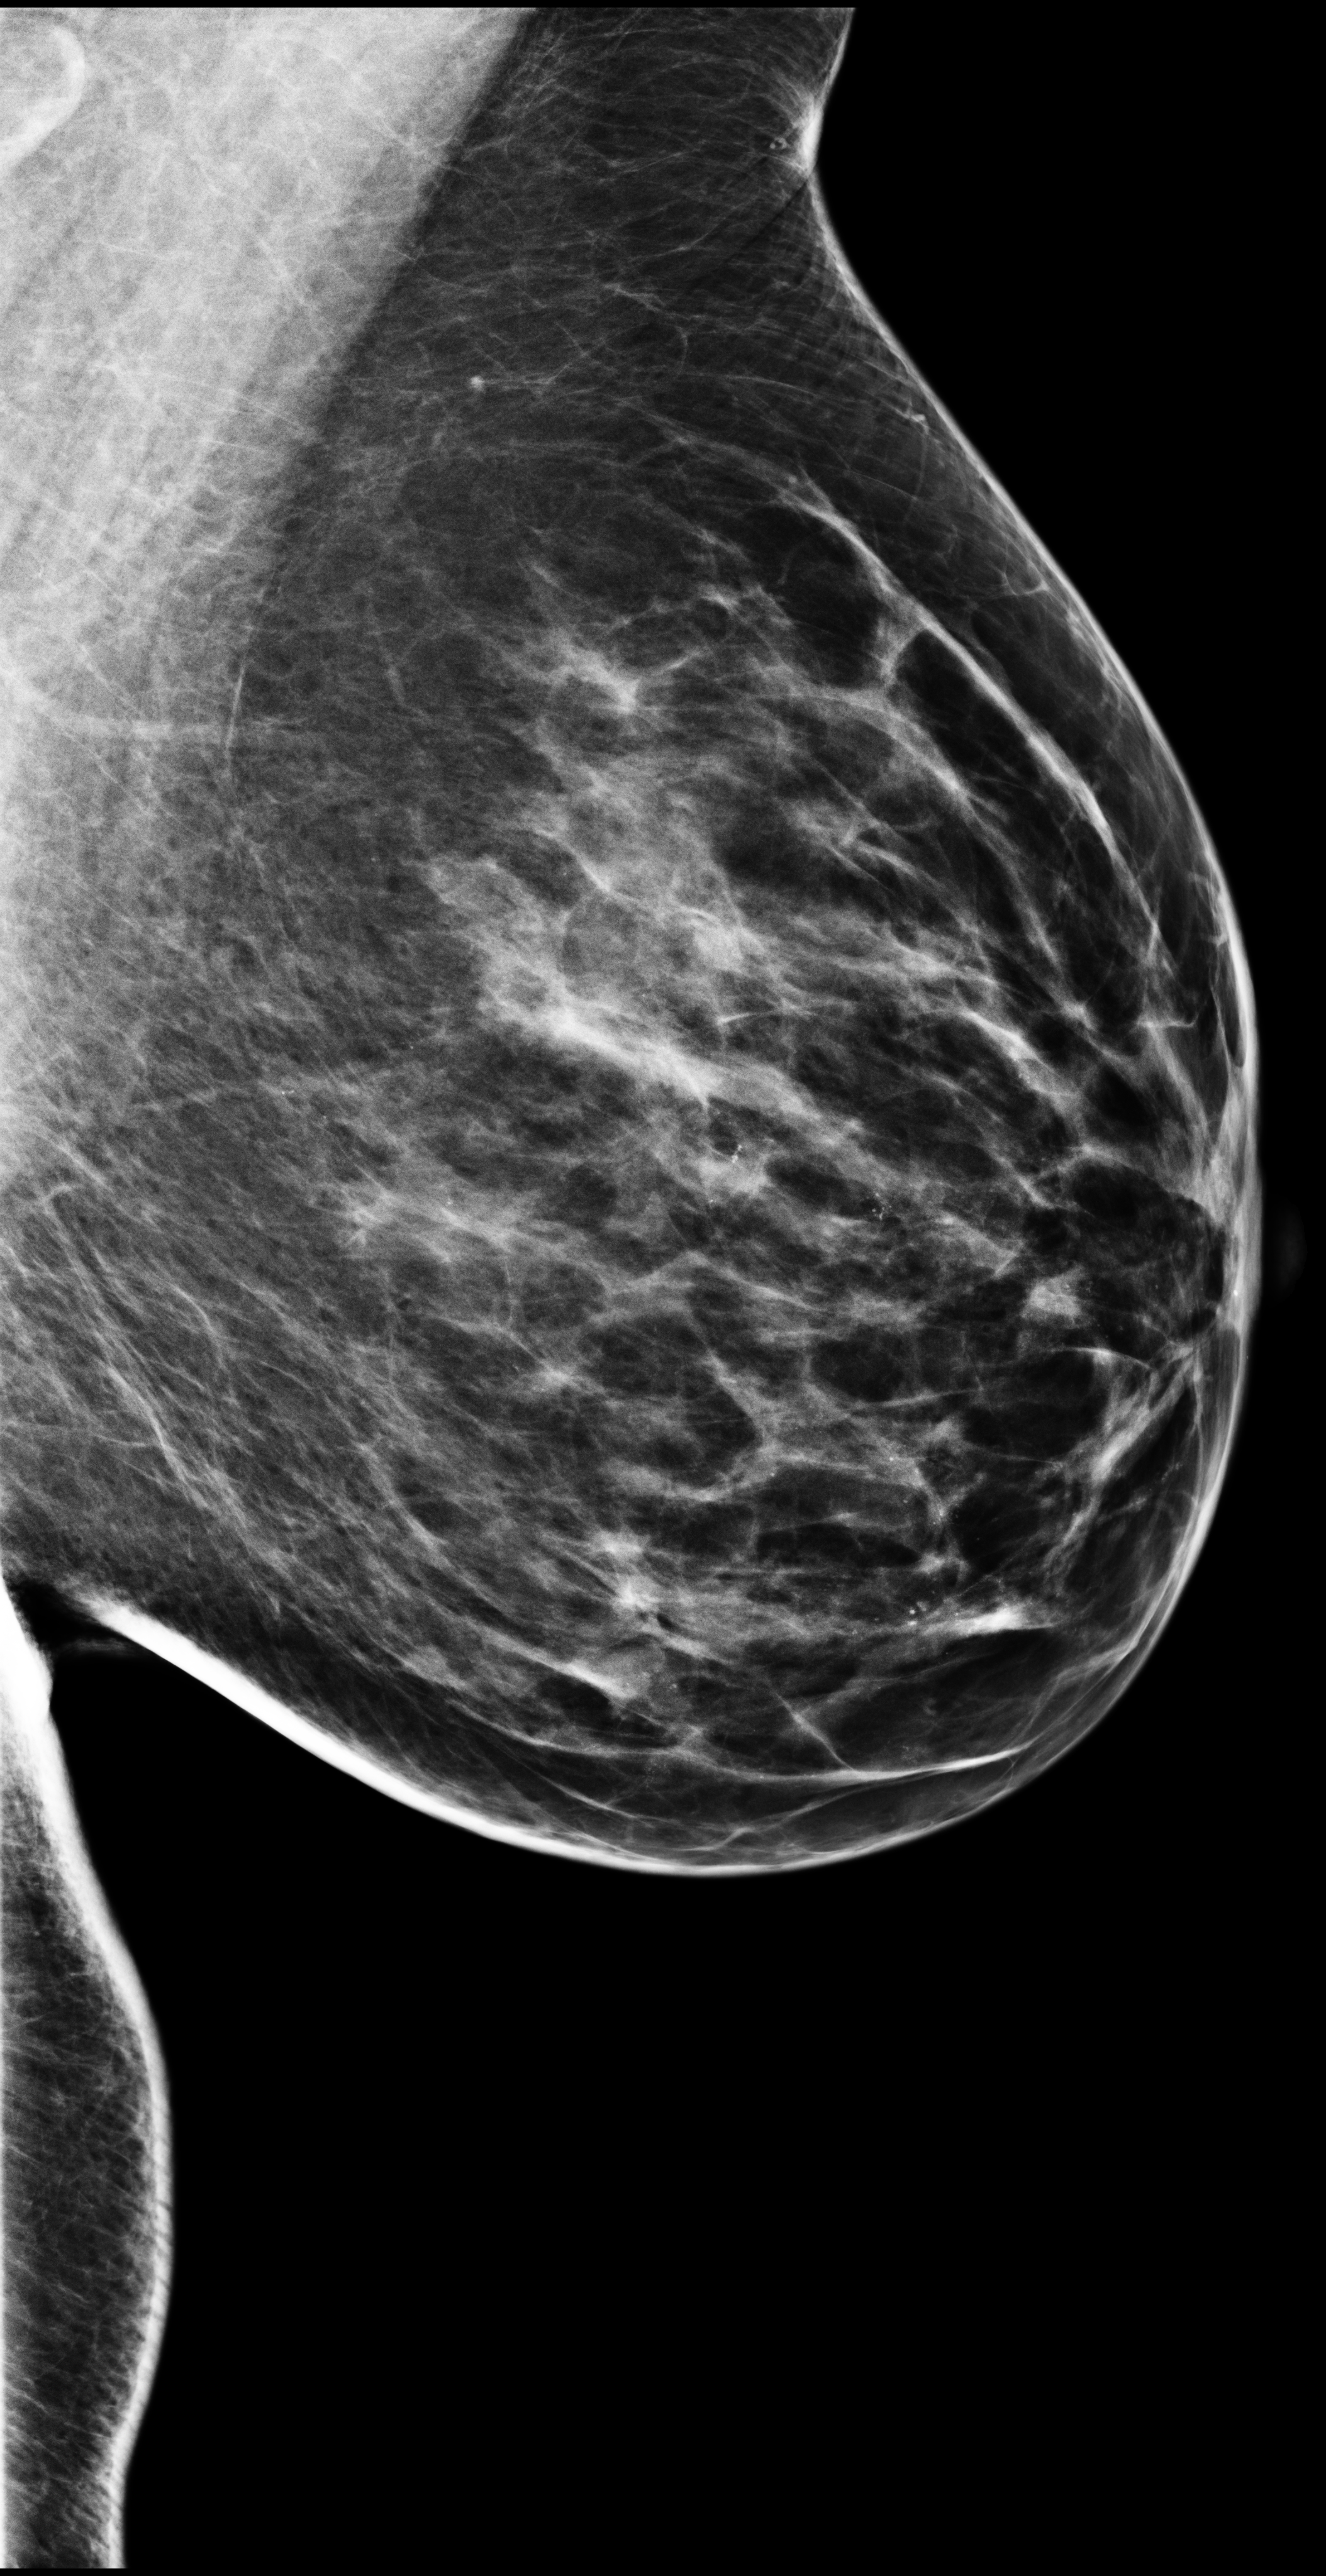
Examination: mammography. Left breast, mediolateral oblique (MLO) view.
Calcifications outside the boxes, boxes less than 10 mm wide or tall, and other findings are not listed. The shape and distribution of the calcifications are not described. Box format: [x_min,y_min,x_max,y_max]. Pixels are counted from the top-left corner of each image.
Marked in image 1: calcifications, at [673,1072,952,1273] and [735,1540,994,1664].
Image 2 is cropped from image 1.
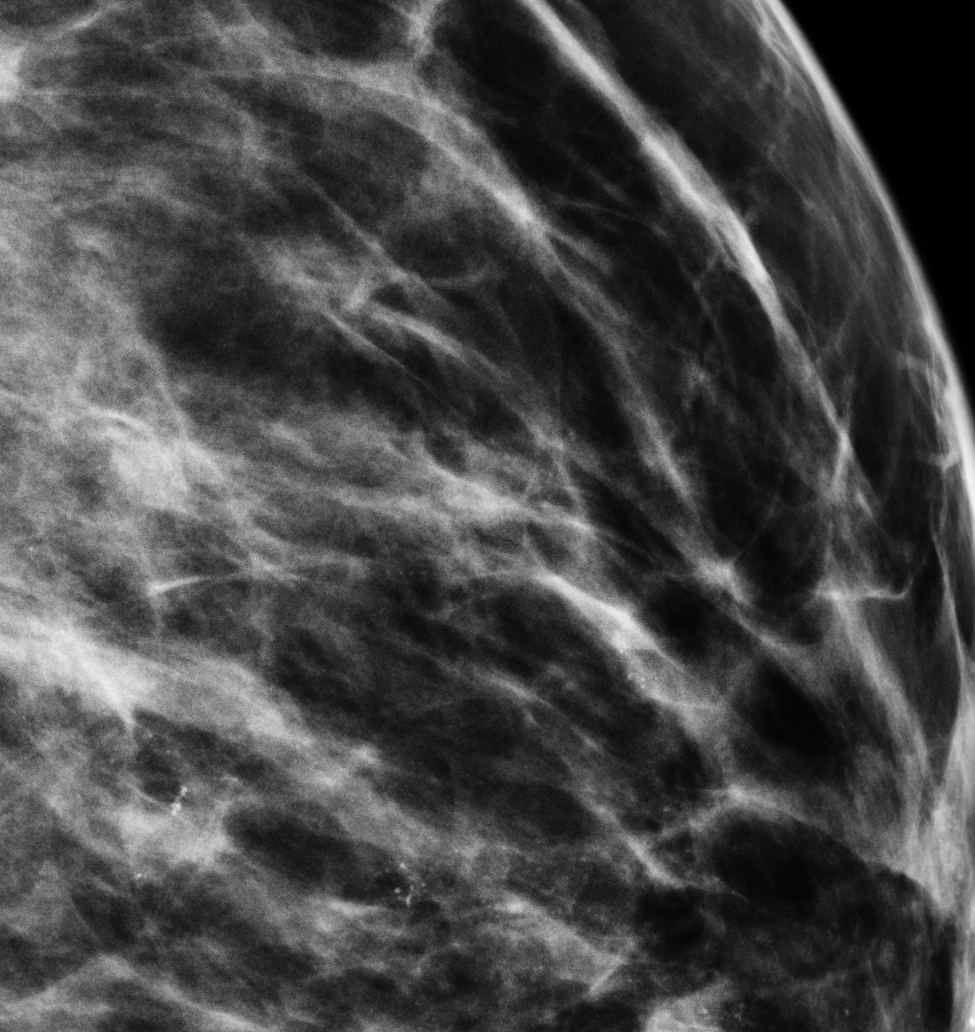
The radiologists marked calcifications in image 2: [78,670,521,990].
Image 2 contains the first of the boxes listed for image 1.
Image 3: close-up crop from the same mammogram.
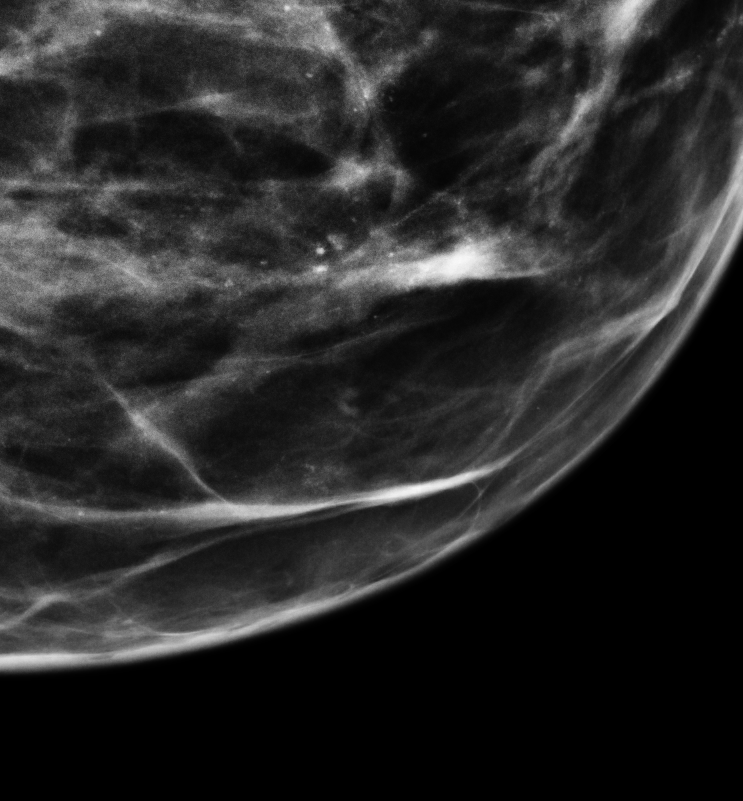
In image 3, the box around the marked calcifications lies at [39,137,450,334].
Image 3 contains the second of the boxes listed for image 1.